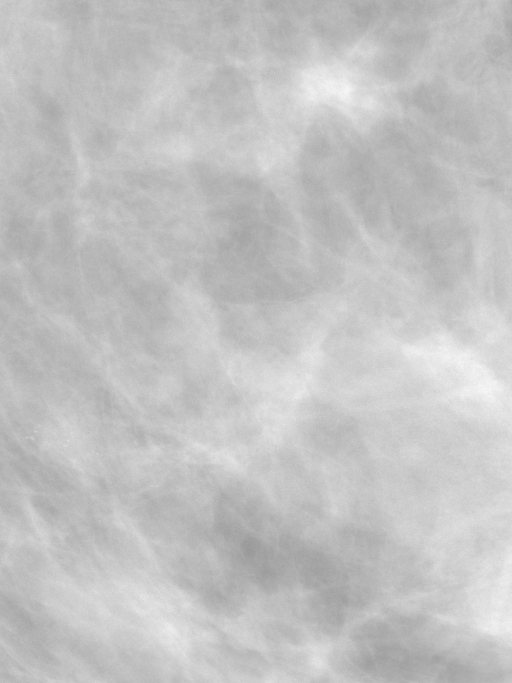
Part of a mammogram, cropped from the full view.
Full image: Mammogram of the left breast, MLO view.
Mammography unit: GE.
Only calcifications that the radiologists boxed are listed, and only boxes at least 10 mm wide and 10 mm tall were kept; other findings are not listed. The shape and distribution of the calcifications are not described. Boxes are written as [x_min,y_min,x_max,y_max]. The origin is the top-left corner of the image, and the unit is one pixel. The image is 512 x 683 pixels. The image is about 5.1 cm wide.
In the image, one box marks microcalcifications, at [21,387,132,498].
Size of the box: about 11 x 11 mm (width x height).